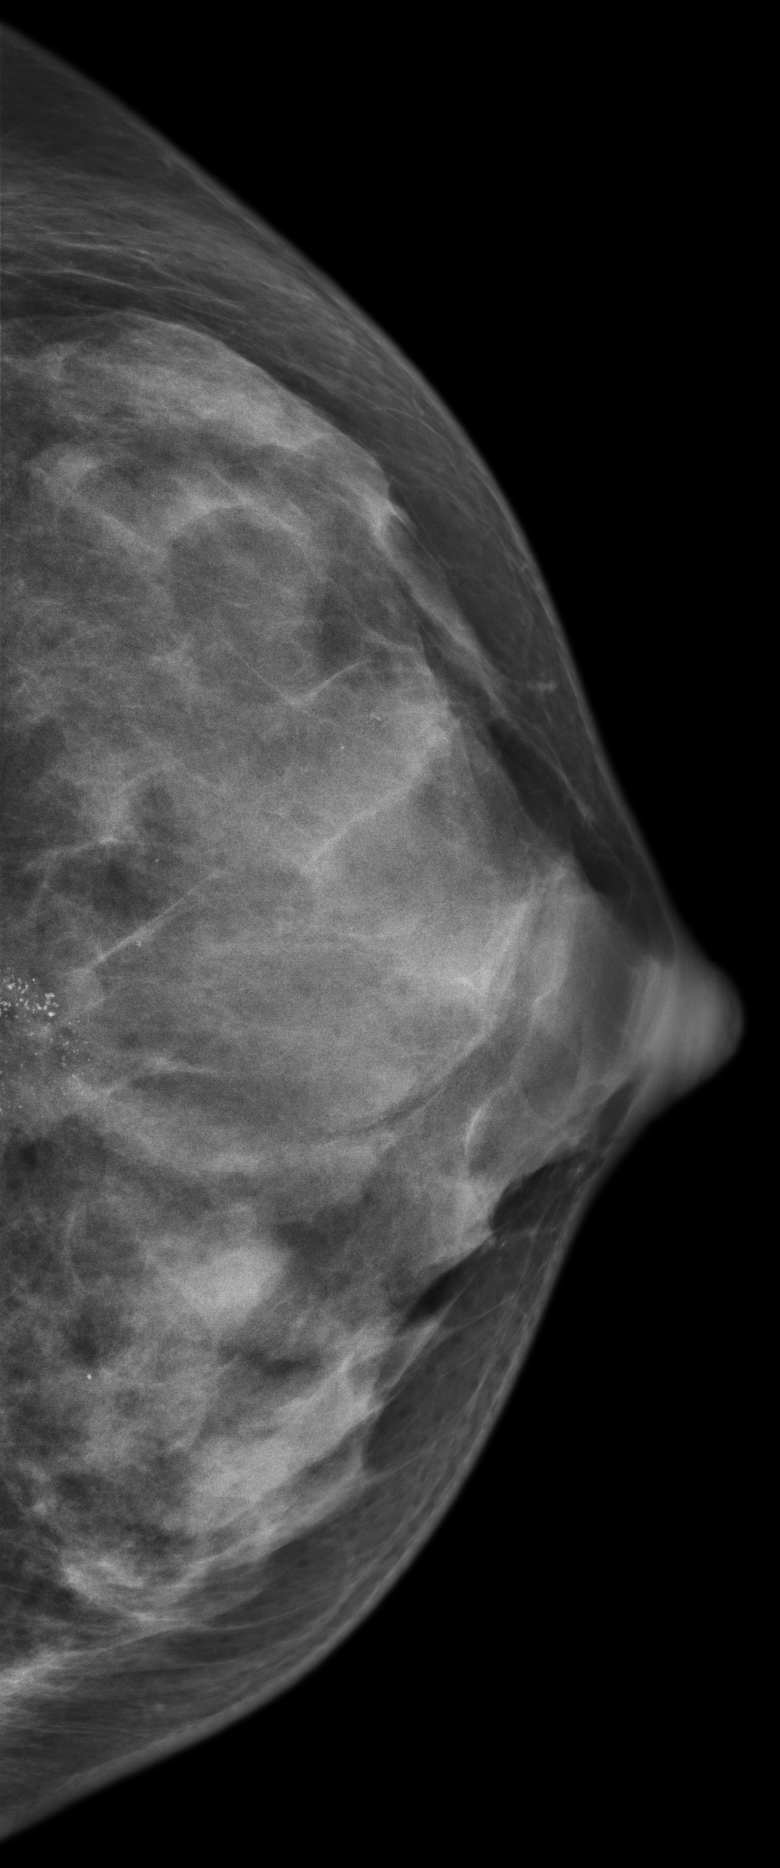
Examination: mammography. Left breast, craniocaudal view.
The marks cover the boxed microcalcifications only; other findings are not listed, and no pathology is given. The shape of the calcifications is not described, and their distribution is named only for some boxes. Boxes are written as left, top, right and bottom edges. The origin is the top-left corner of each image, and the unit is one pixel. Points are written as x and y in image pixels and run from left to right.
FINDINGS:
A microcalcification cluster is marked in image 1 (one box): {"left": 1, "top": 950, "right": 107, "bottom": 1127}.
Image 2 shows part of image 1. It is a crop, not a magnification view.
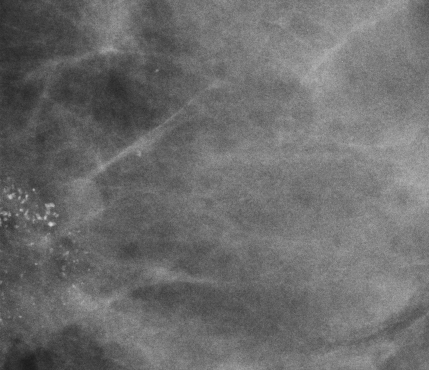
In image 2, the box around the marked calcifications lies at {"left": 1, "top": 160, "right": 107, "bottom": 337}.
The radiologists marked 36 calcifications individually in image 2, at {"x": 9, "y": 214}, {"x": 9, "y": 316}, {"x": 10, "y": 196}, {"x": 17, "y": 214}, {"x": 17, "y": 226}, {"x": 19, "y": 190}, {"x": 19, "y": 197}, {"x": 20, "y": 316}, {"x": 21, "y": 210}, {"x": 21, "y": 275}, {"x": 23, "y": 201}, {"x": 25, "y": 214}, {"x": 26, "y": 196}, {"x": 31, "y": 243}, {"x": 33, "y": 303}, {"x": 34, "y": 189}, {"x": 36, "y": 263}, {"x": 39, "y": 217}, {"x": 45, "y": 217}, {"x": 47, "y": 213}, {"x": 51, "y": 205}, {"x": 51, "y": 224}, {"x": 51, "y": 249}, {"x": 57, "y": 215}, {"x": 63, "y": 268}, {"x": 64, "y": 274}, {"x": 64, "y": 303}, {"x": 67, "y": 252}, {"x": 69, "y": 233}, {"x": 73, "y": 286}, {"x": 74, "y": 241}, {"x": 74, "y": 261}, {"x": 76, "y": 250}, {"x": 78, "y": 231}, {"x": 85, "y": 252}, {"x": 88, "y": 269}.